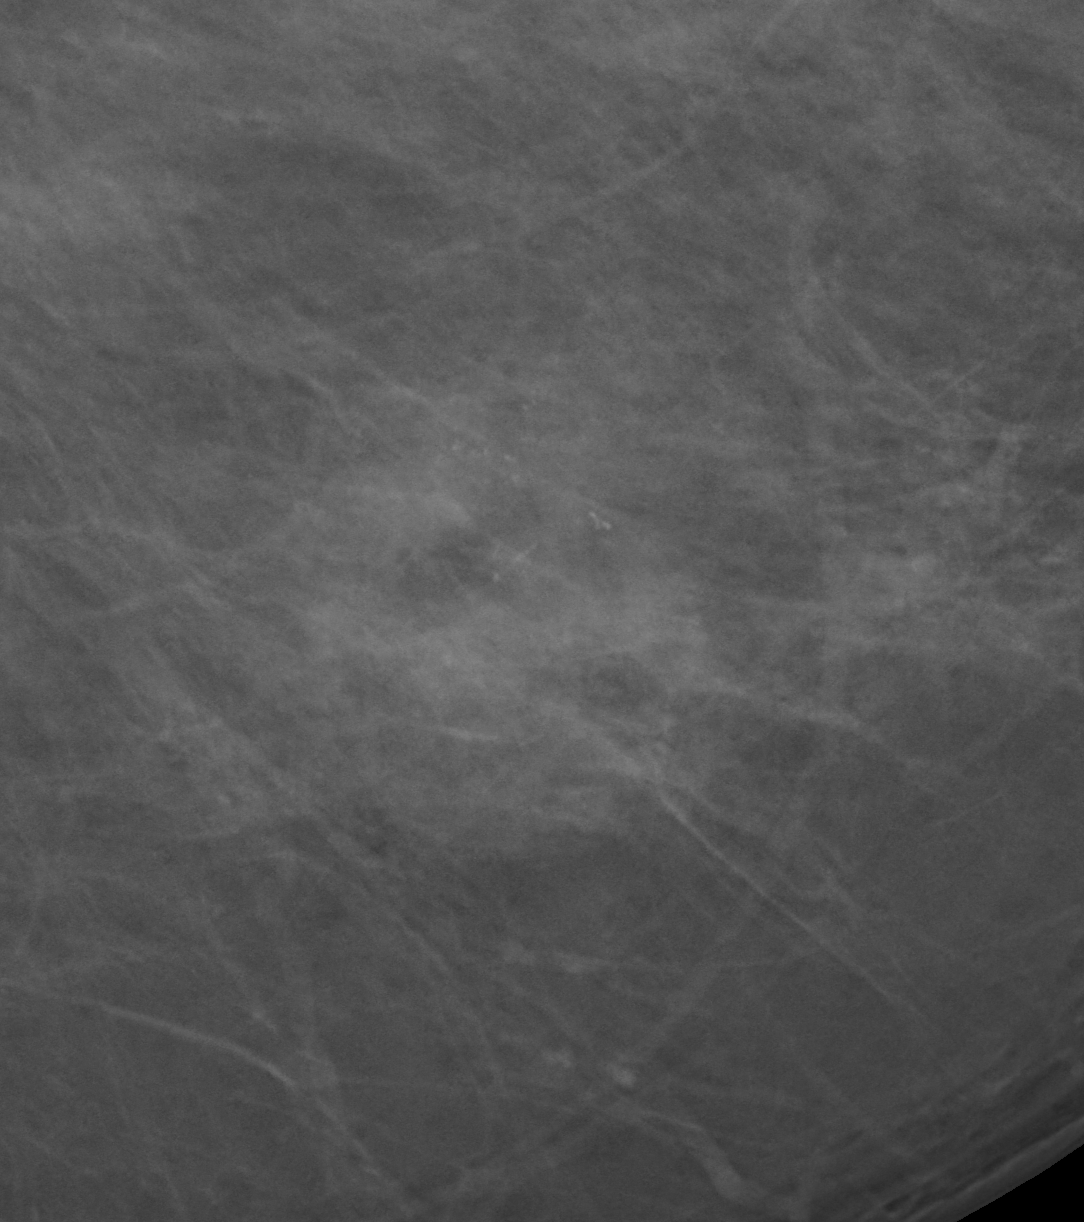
Cropped detail of a digital mammogram.
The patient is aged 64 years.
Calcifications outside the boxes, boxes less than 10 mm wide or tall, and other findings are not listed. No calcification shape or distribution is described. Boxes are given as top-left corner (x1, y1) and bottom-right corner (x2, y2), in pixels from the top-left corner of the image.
In the image, one box marks calcifications, at {"x1": 299, "y1": 355, "x2": 703, "y2": 717}.